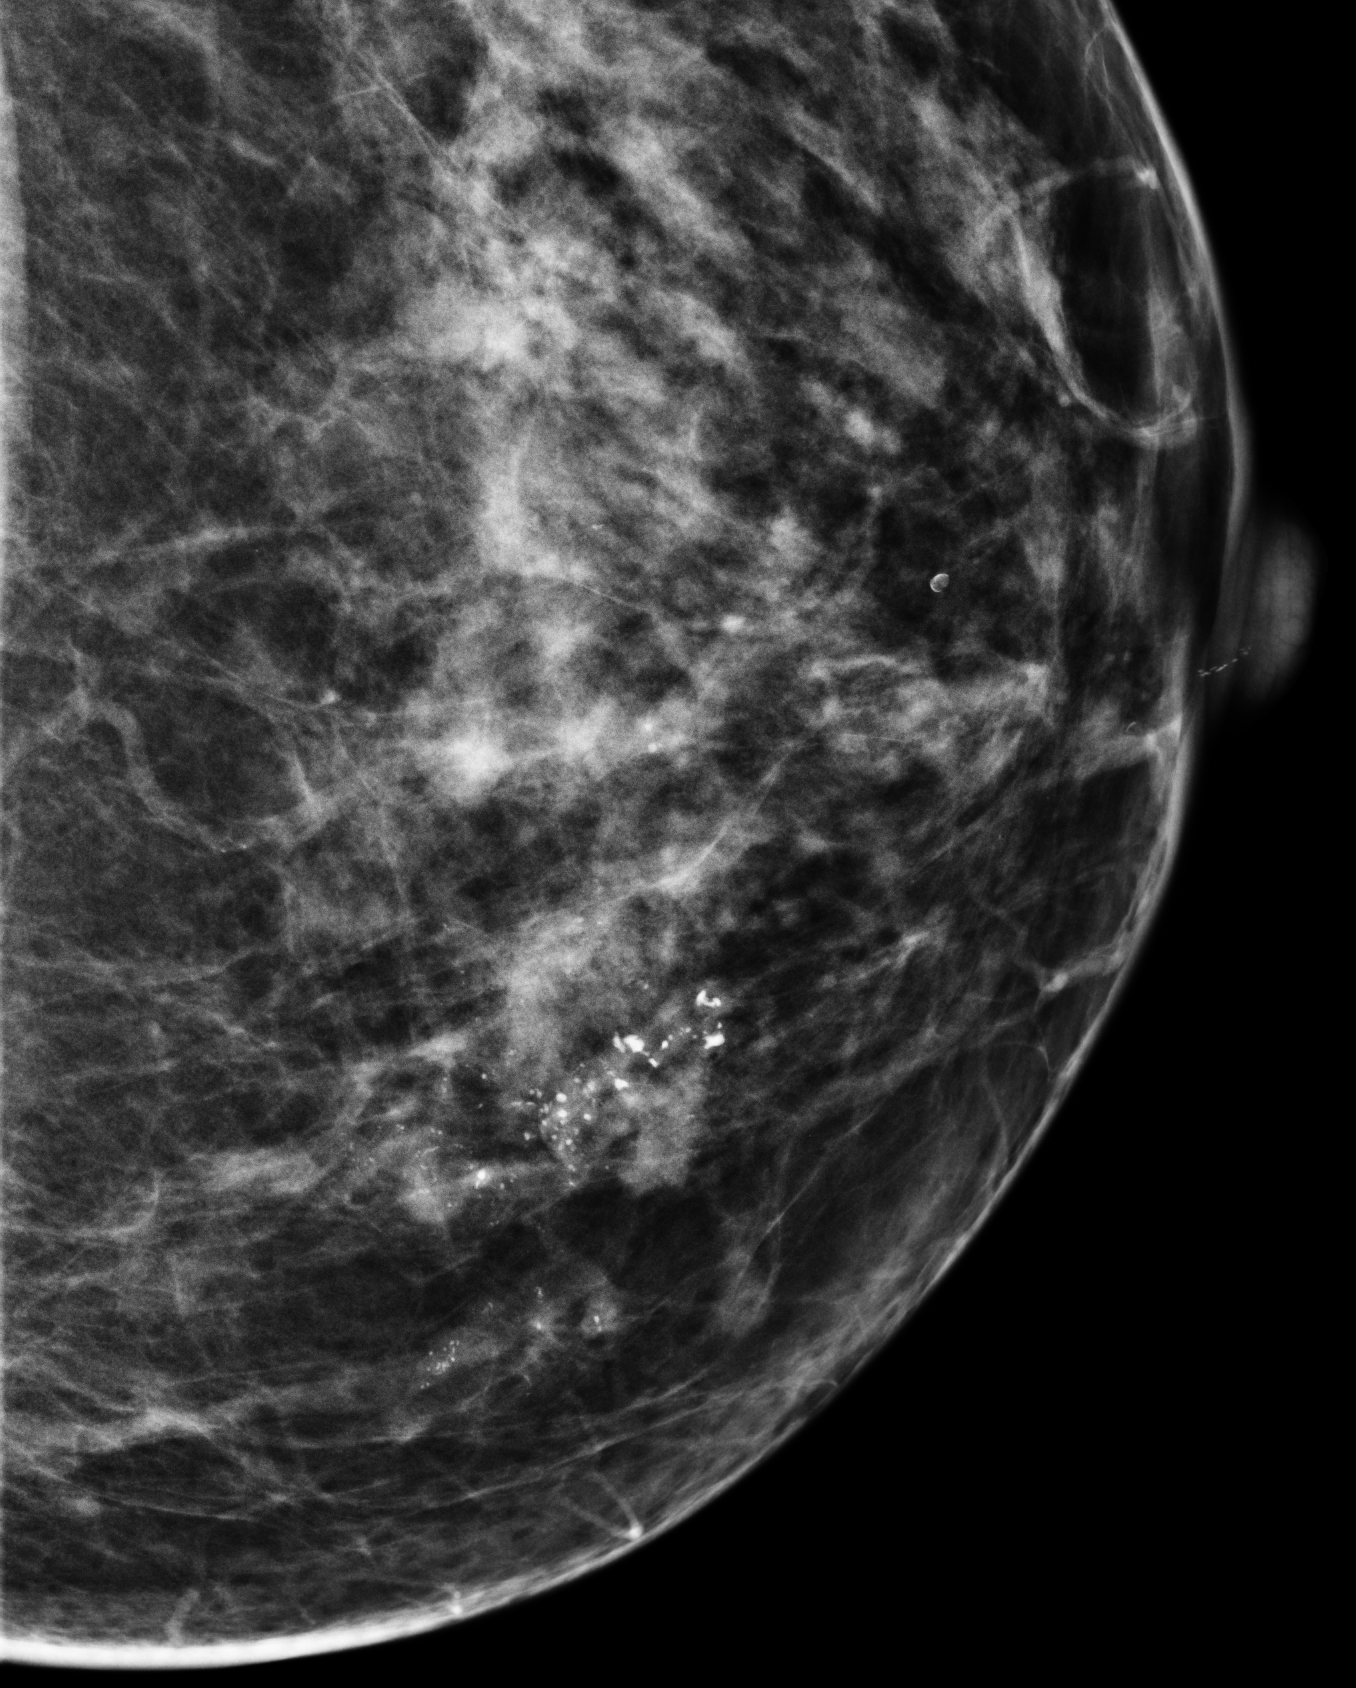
This image is cropped from a mammogram.
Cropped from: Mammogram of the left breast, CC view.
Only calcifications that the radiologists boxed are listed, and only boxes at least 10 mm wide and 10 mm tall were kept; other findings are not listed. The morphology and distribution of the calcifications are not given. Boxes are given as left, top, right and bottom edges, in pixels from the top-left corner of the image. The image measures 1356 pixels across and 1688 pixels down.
Microcalcifications are marked (one box): {"left": 291, "top": 978, "right": 736, "bottom": 1388}.